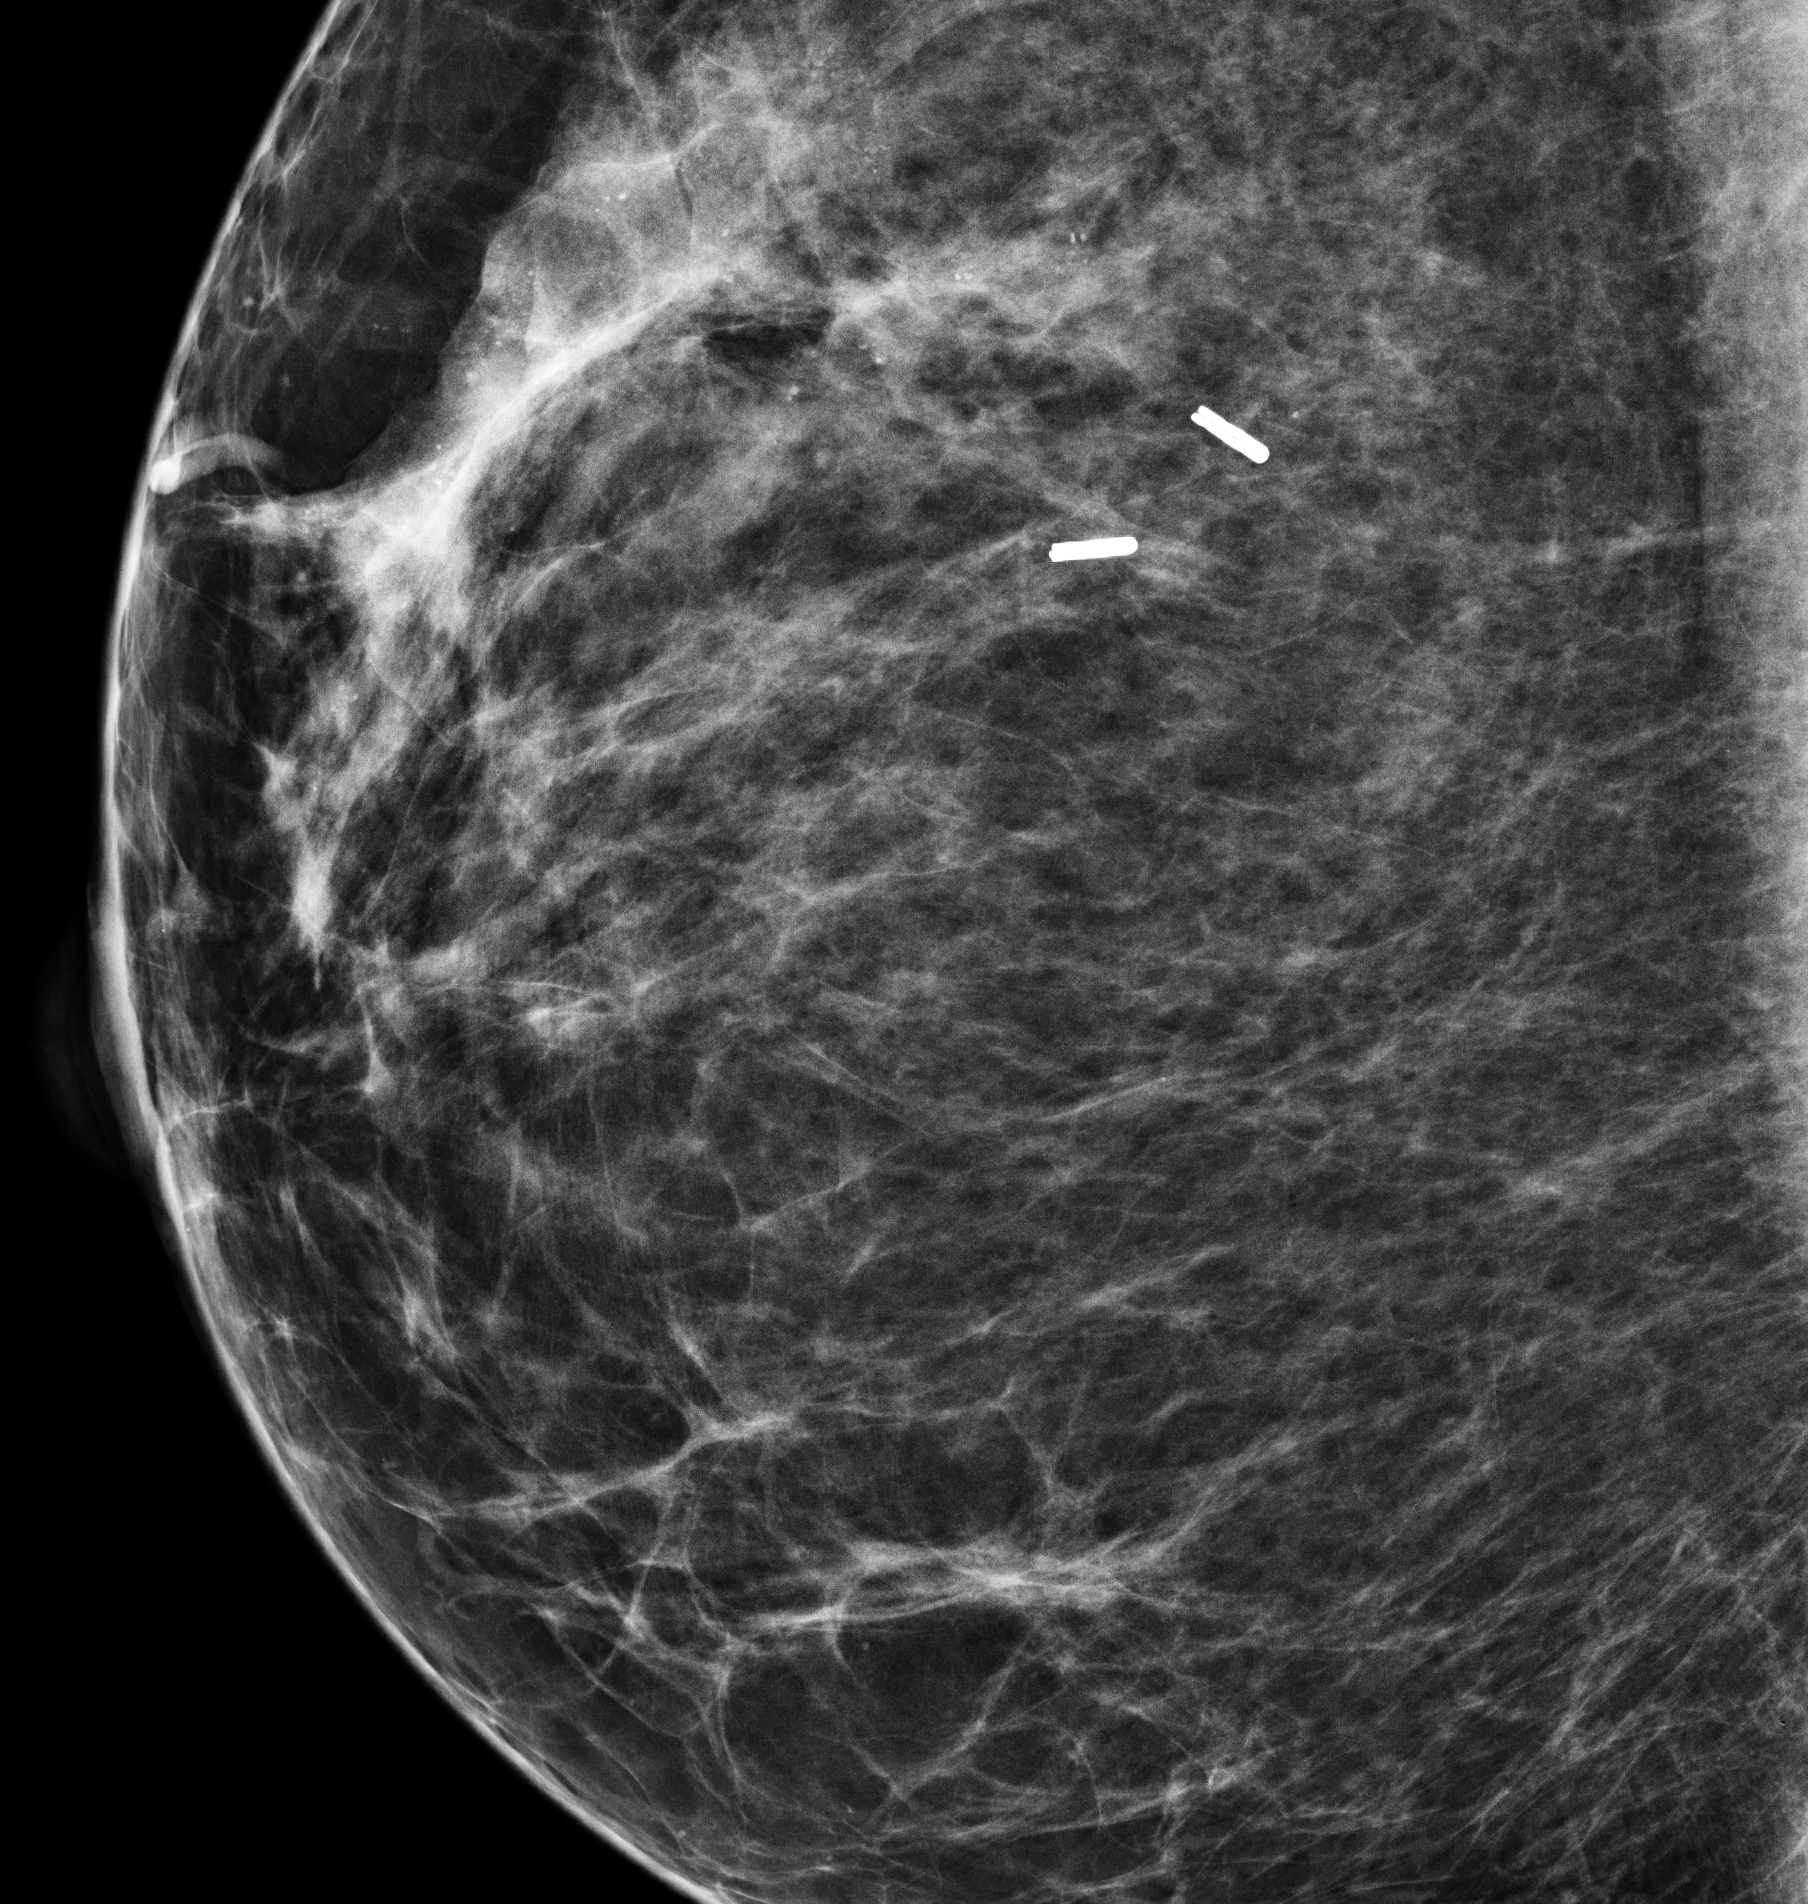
Close-up crop from a mammogram.
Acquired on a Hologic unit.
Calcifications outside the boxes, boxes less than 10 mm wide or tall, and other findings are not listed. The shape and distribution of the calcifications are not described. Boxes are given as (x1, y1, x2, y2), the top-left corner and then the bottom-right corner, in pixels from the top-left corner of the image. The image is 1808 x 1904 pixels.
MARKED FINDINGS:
The radiologists marked calcifications: (432, 109, 1143, 472).